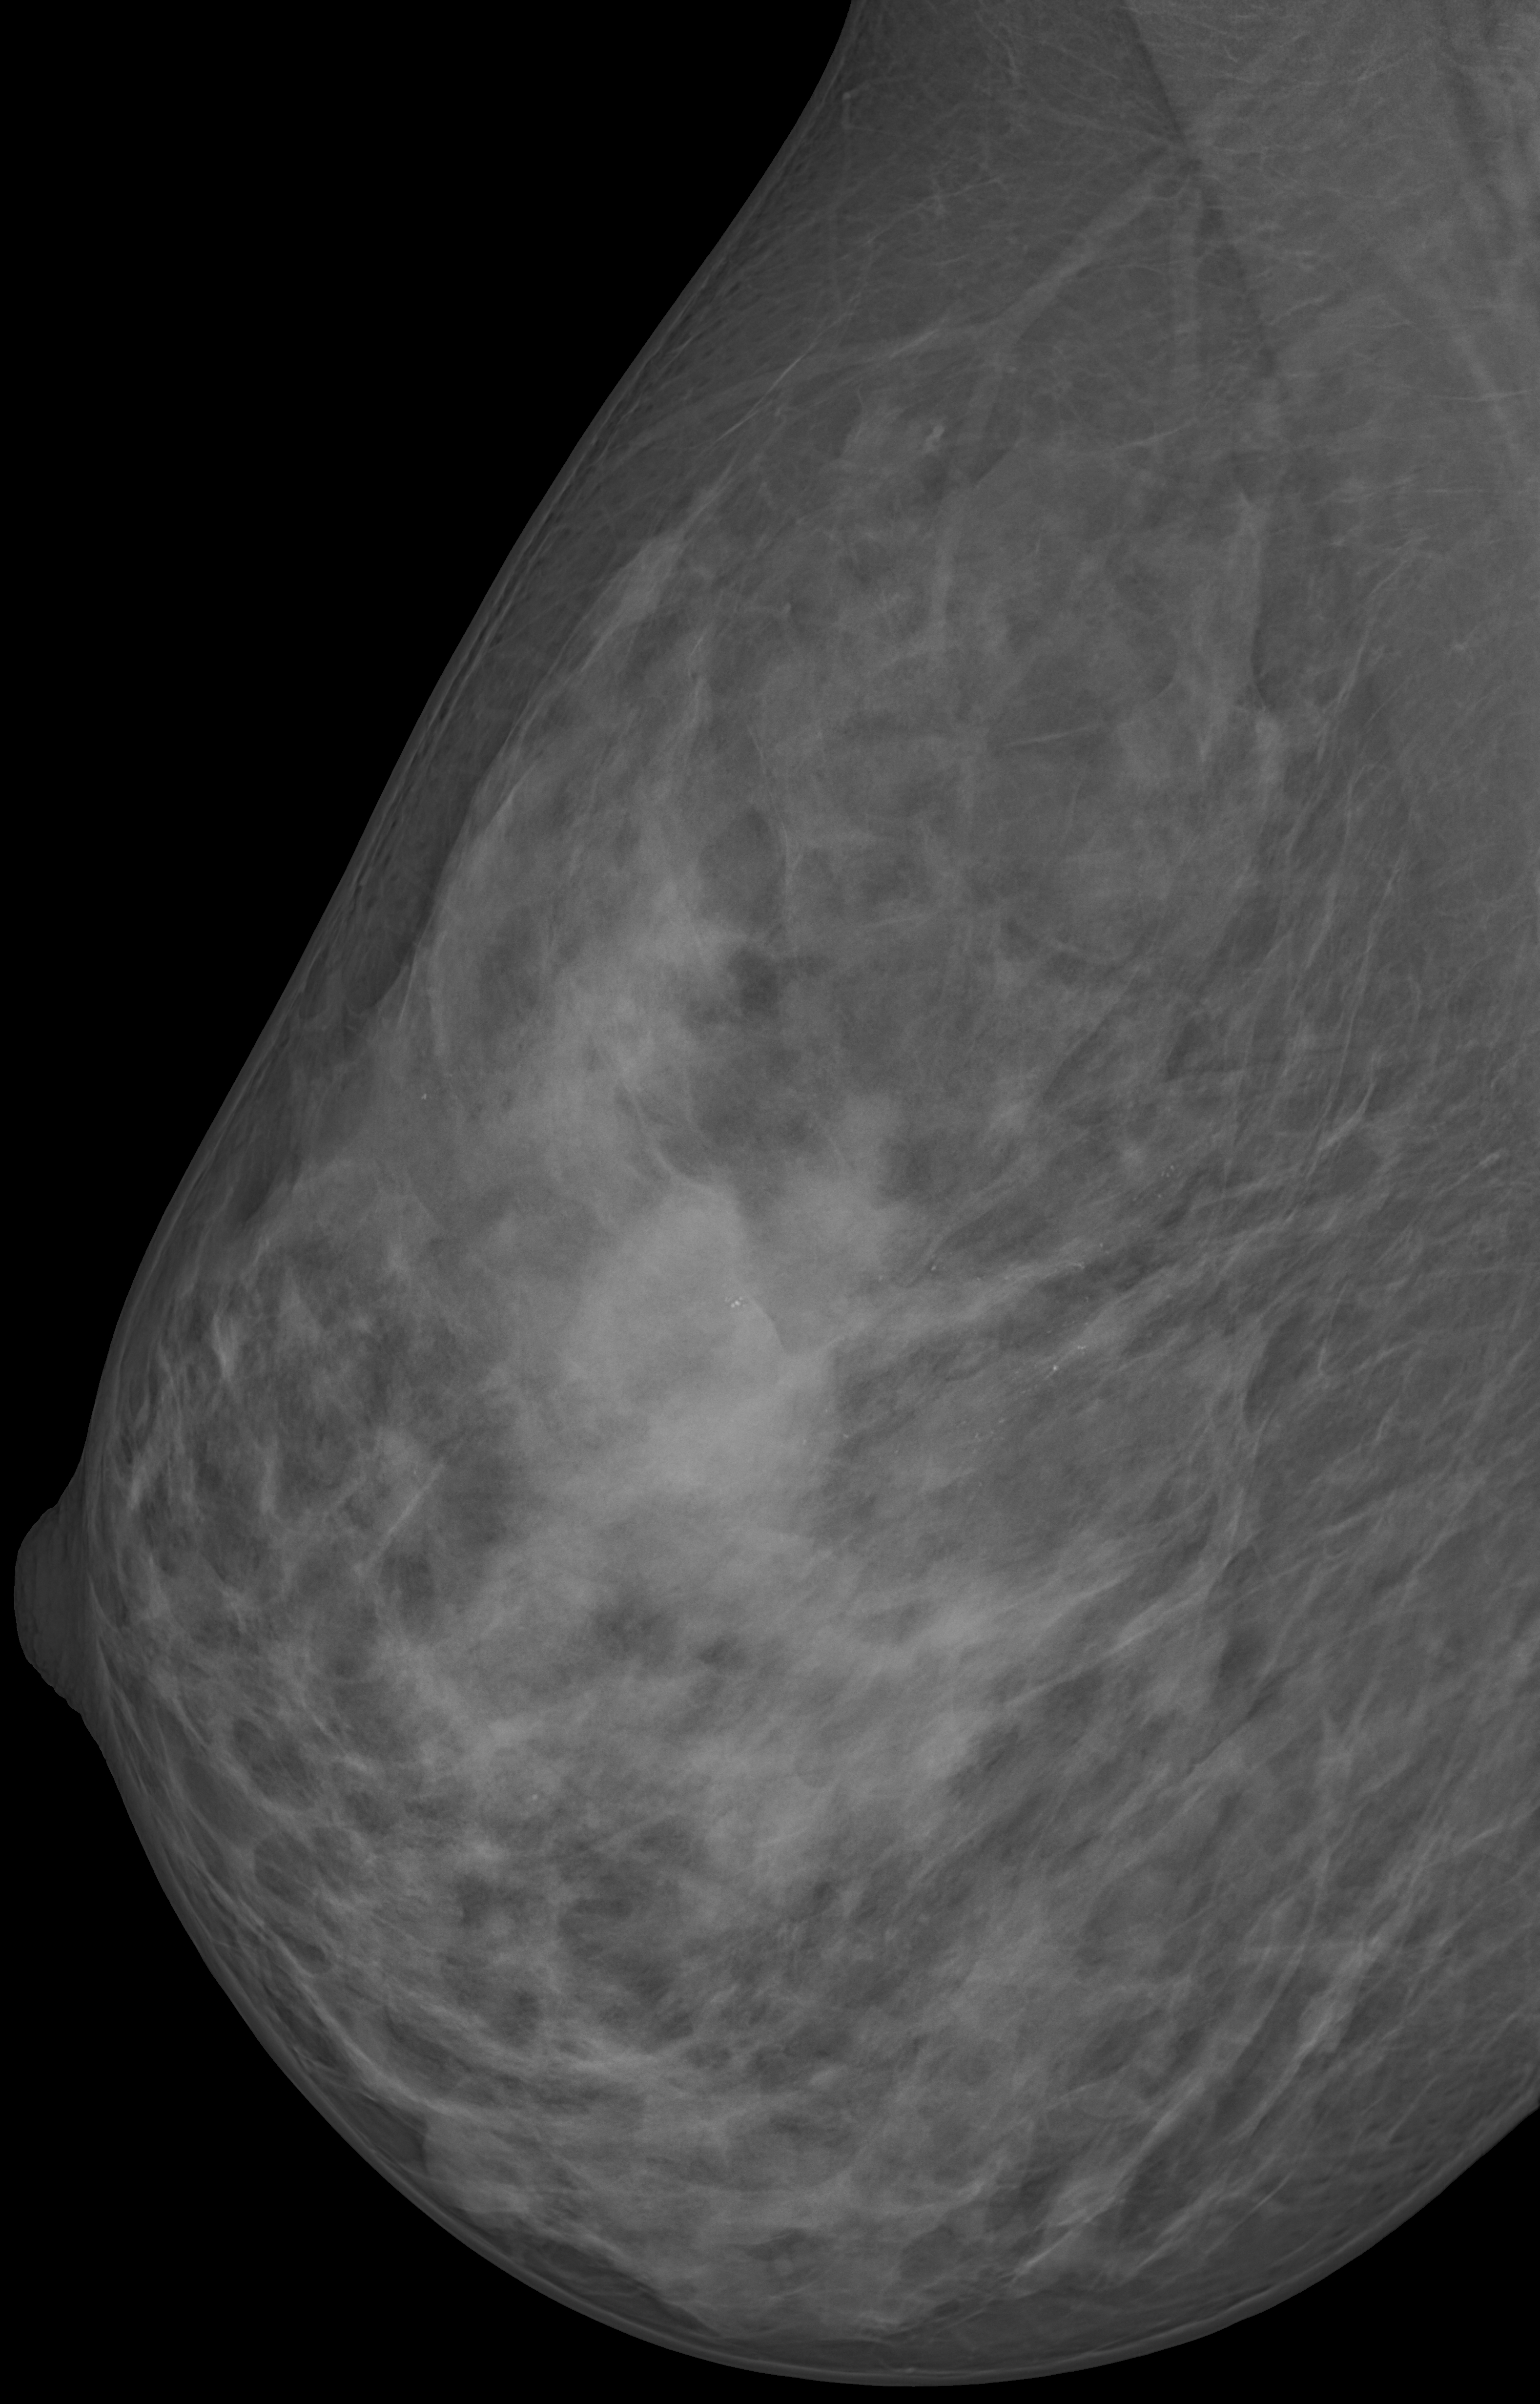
Mammogram of the right breast, mediolateral oblique (MLO) view.
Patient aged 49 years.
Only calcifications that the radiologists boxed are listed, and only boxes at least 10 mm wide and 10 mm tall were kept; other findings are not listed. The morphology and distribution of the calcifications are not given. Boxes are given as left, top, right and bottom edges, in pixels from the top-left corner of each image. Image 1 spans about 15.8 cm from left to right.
Marked calcifications in image 1: (left=729, top=1145, right=1222, bottom=1494)
Box size (width x height): about 51 x 36 mm
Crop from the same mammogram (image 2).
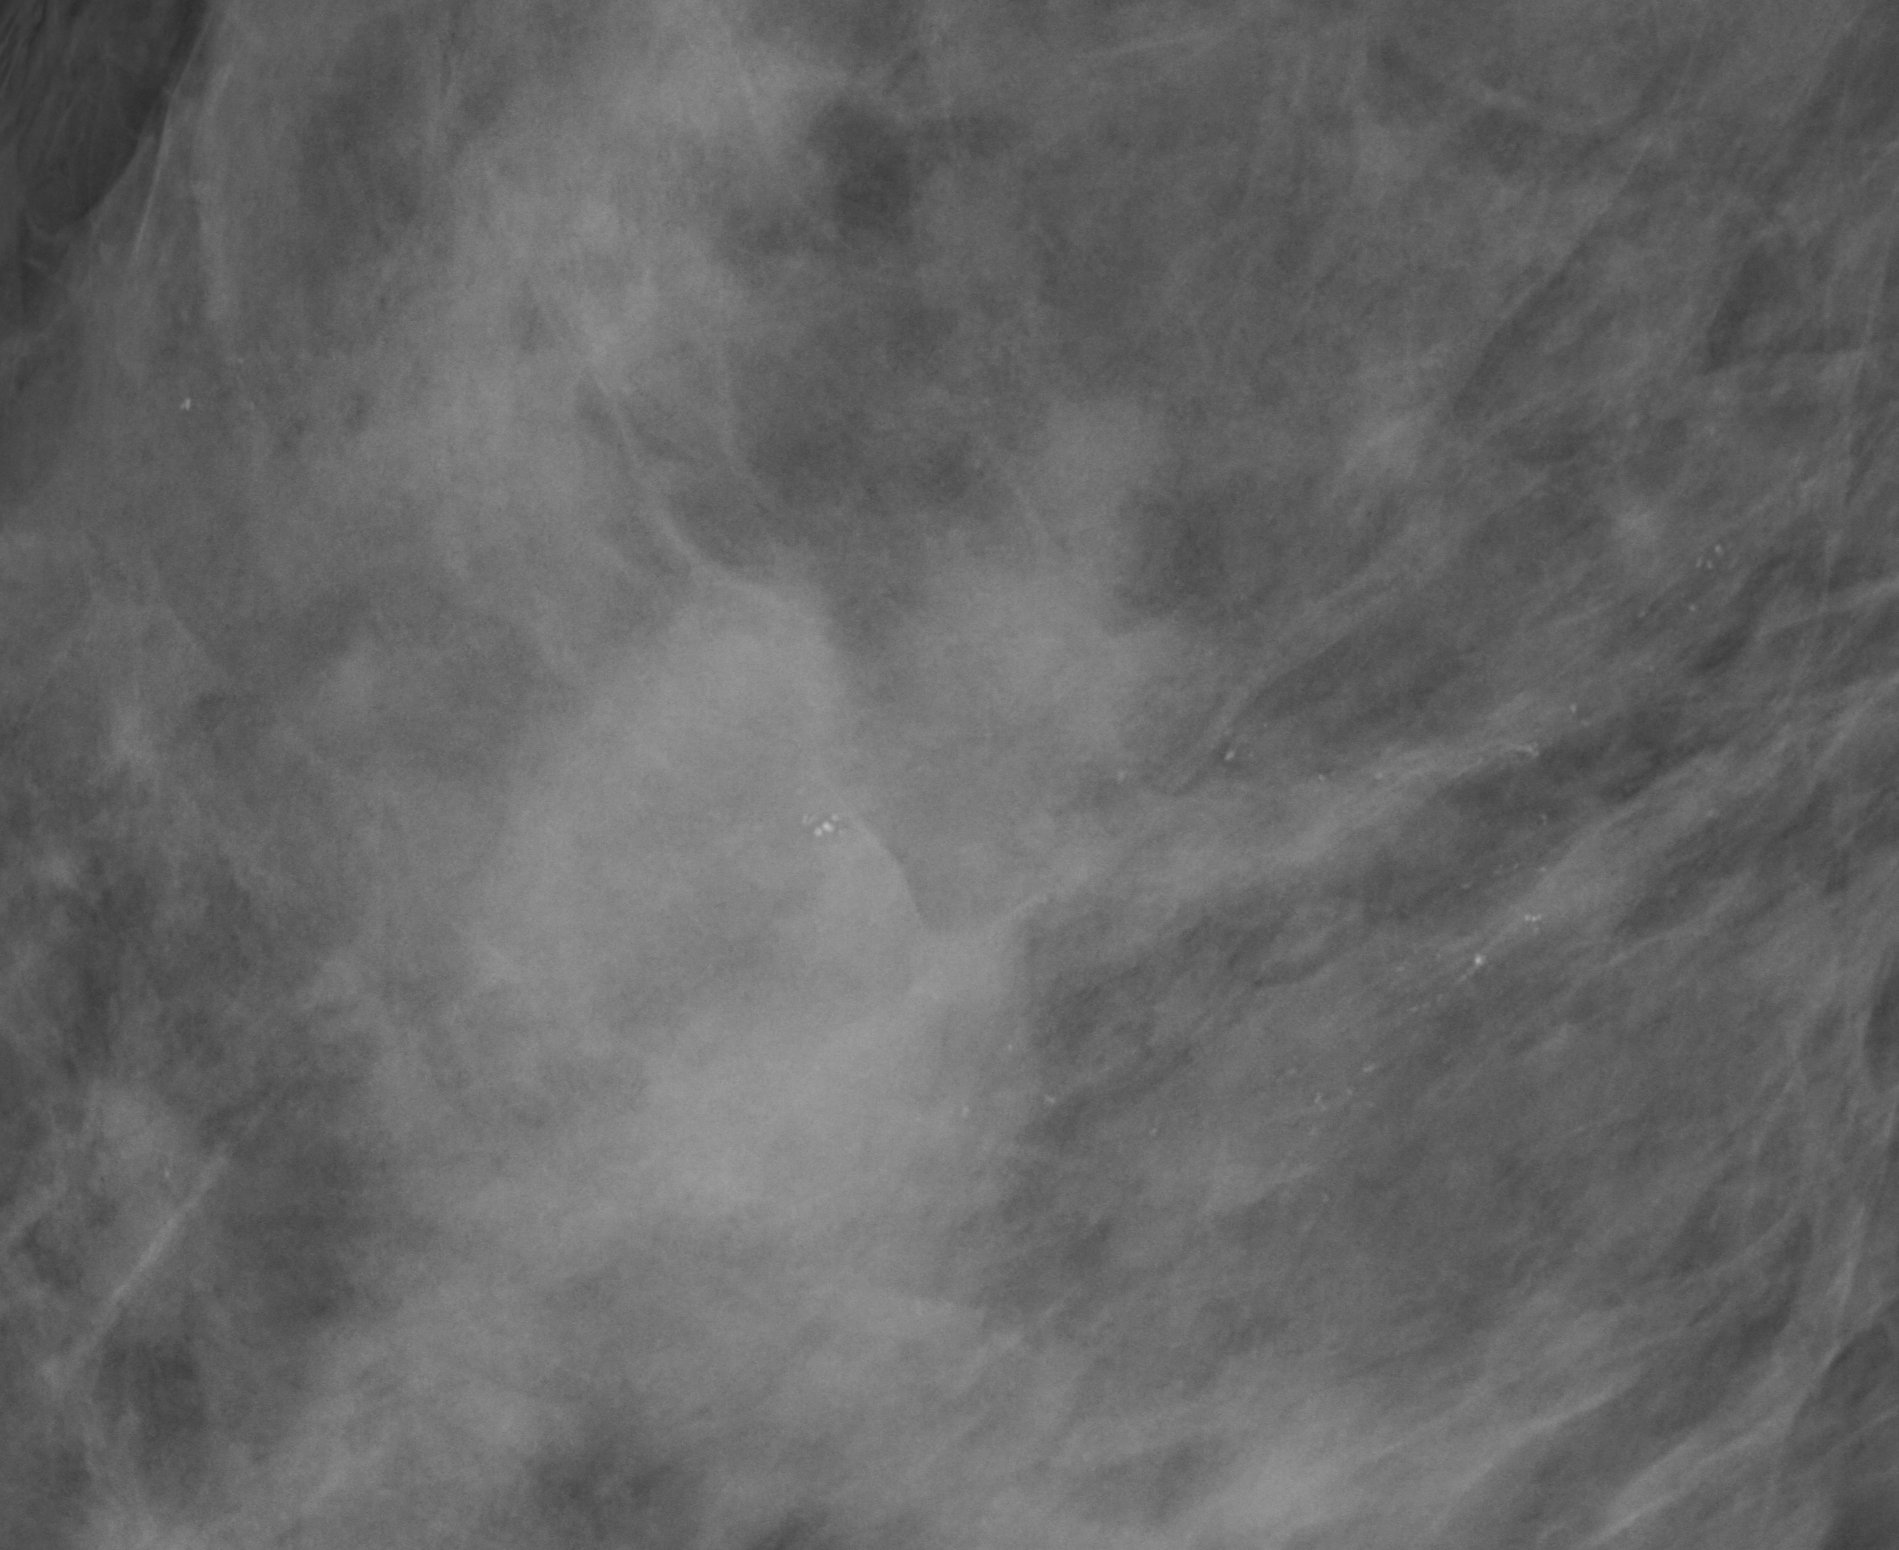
Marked calcifications in image 2: (left=810, top=503, right=1821, bottom=1219)